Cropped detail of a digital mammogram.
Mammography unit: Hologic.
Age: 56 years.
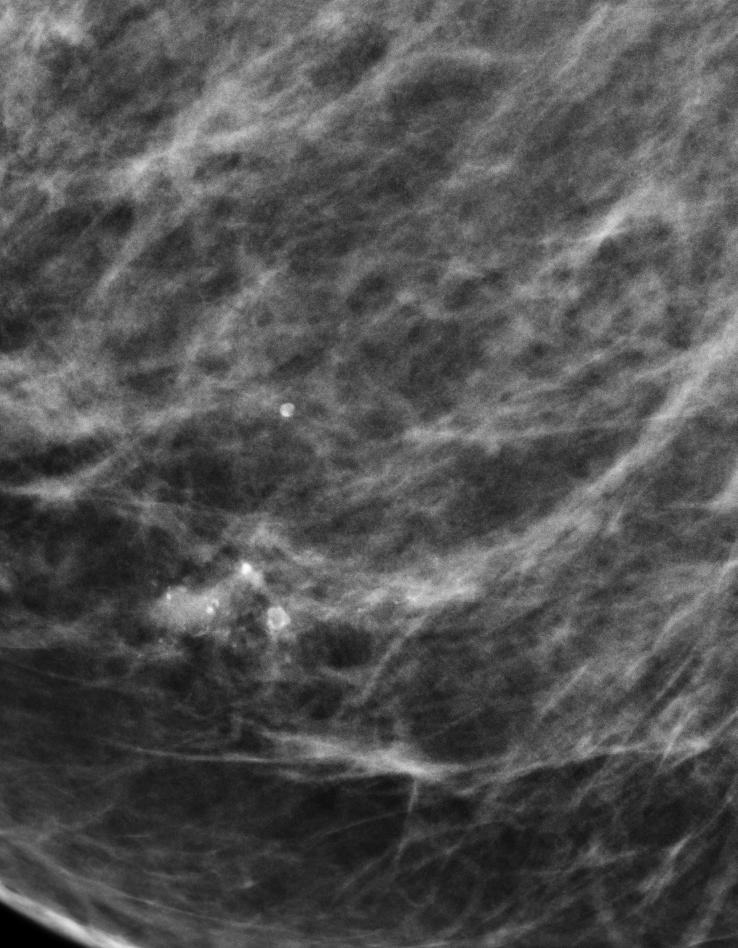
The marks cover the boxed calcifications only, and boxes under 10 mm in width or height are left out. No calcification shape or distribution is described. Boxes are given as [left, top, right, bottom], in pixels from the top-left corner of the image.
{"finding": "microcalcifications", "boxes": [[131, 507, 321, 675]]}